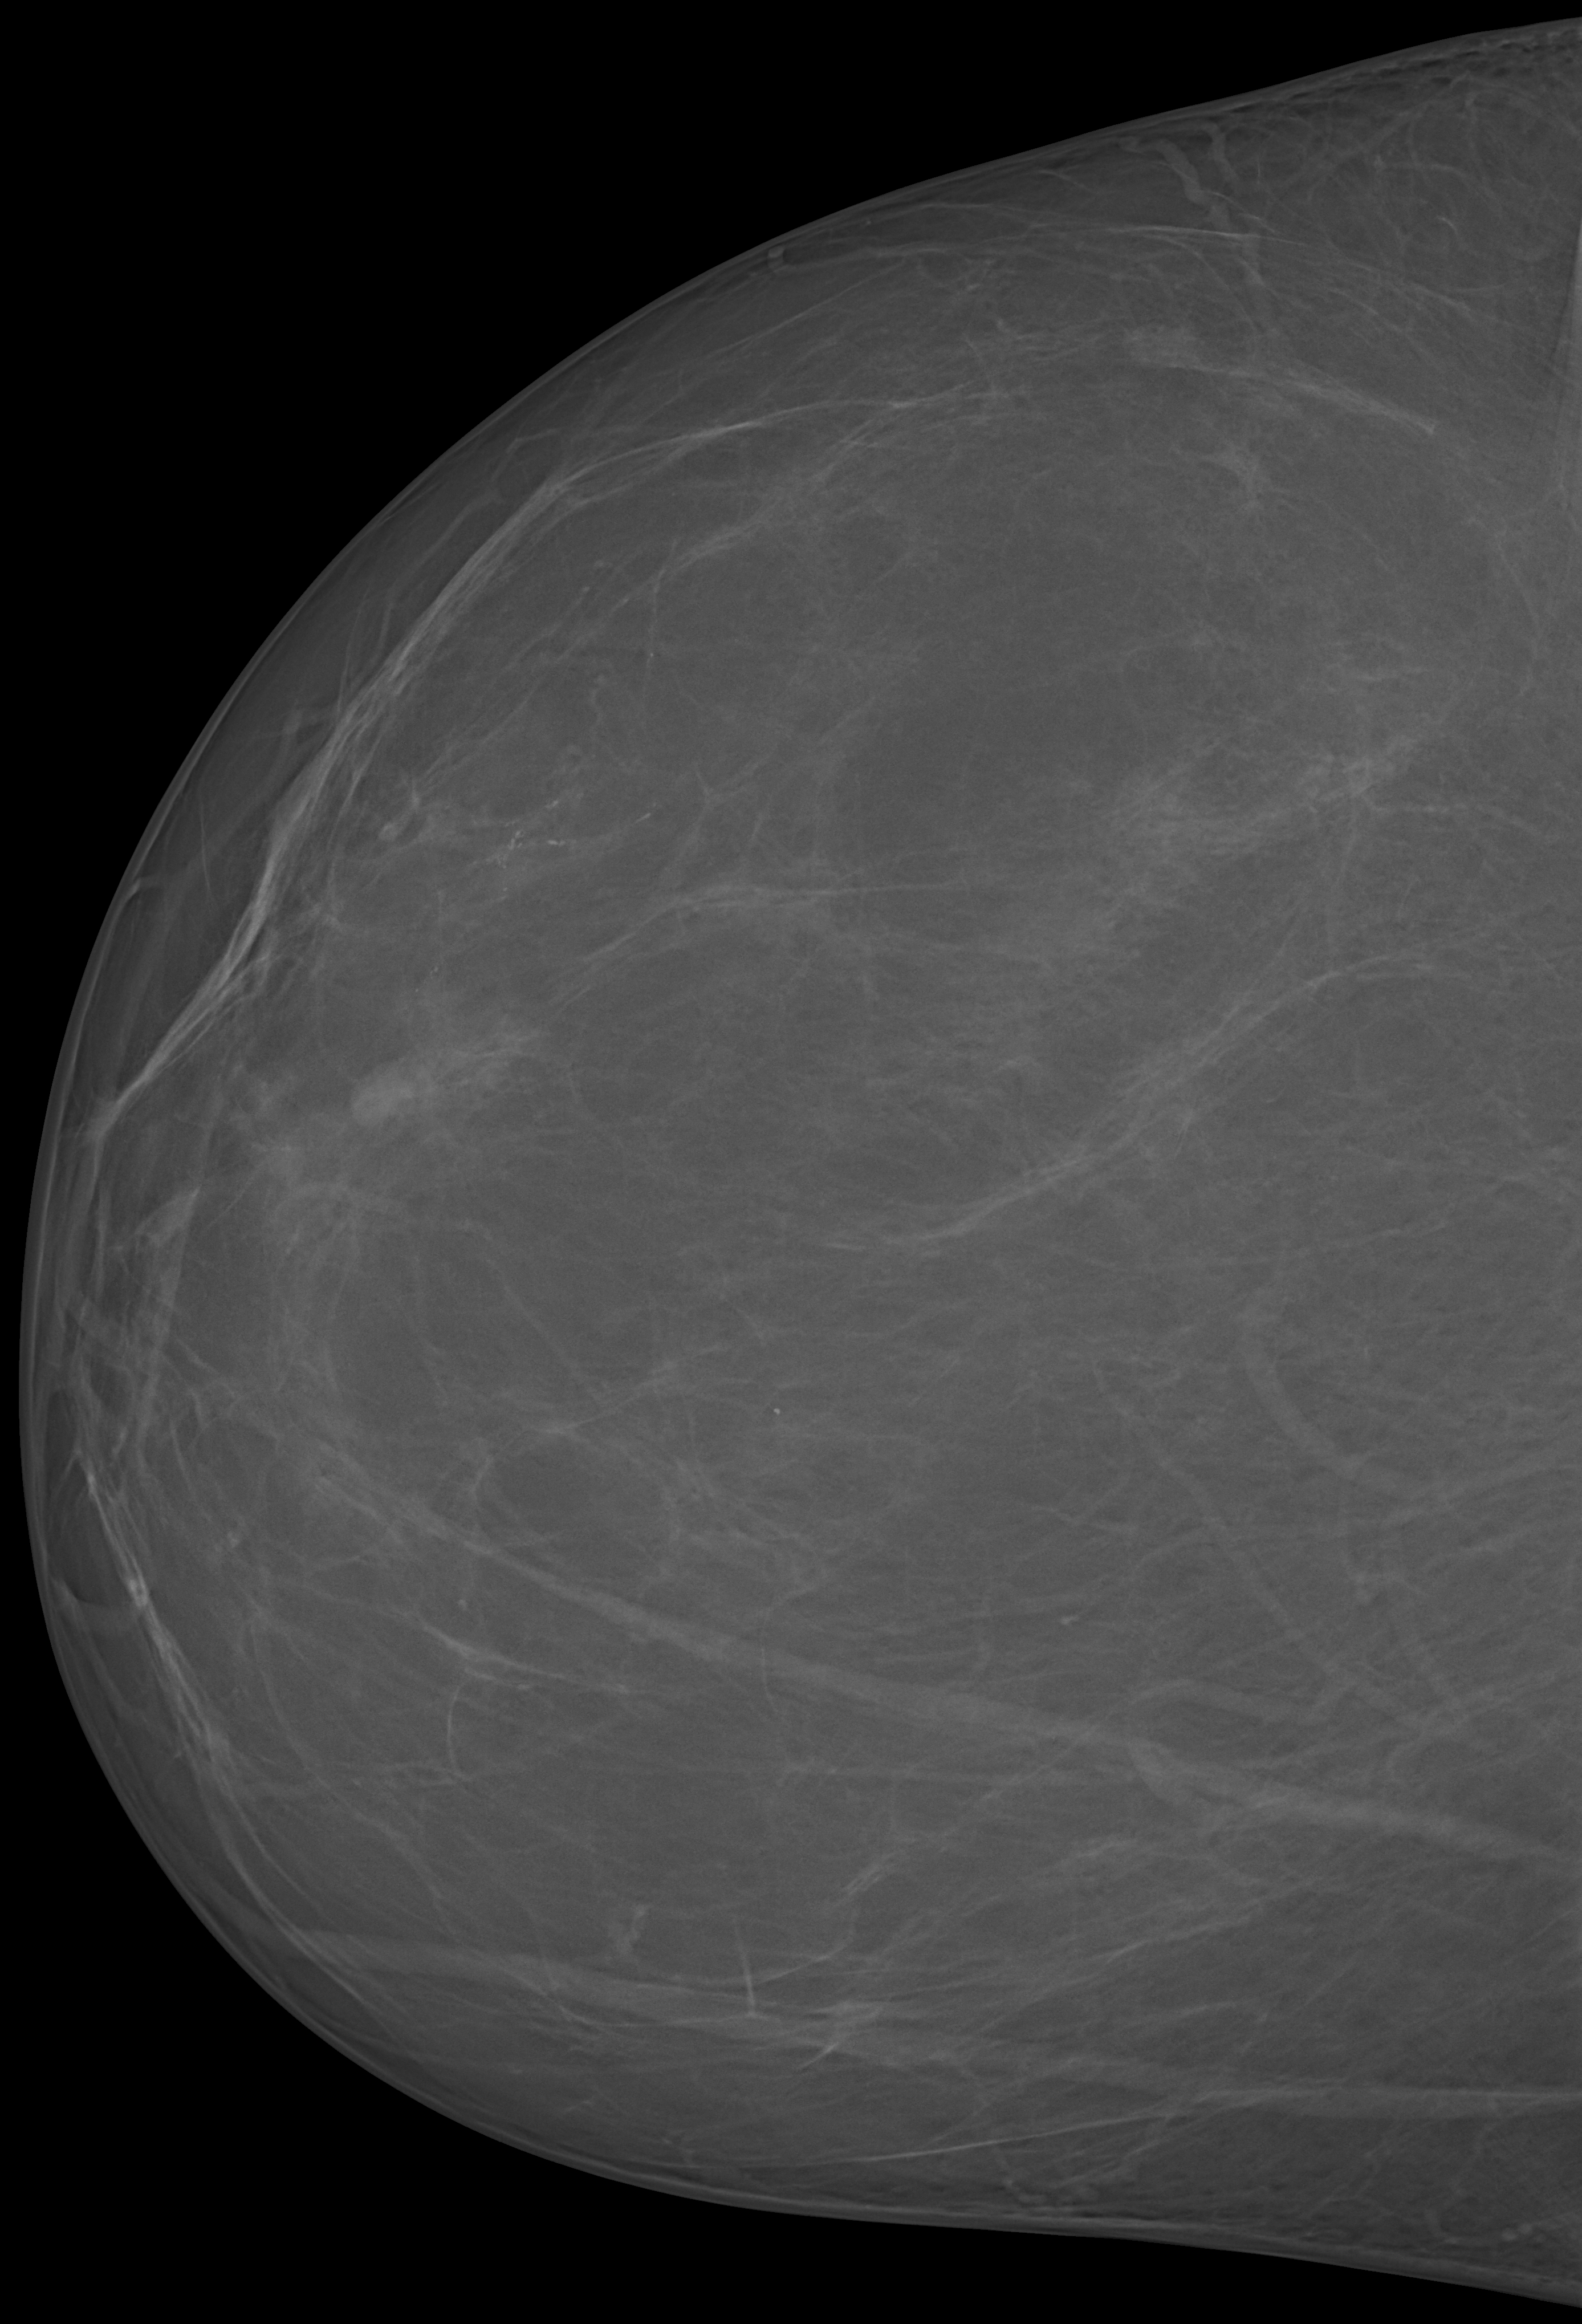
Digital mammography, right breast, craniocaudal projection.
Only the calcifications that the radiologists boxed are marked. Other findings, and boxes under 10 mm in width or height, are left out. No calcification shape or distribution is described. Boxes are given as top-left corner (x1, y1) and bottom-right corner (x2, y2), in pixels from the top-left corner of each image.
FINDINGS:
Calcifications are marked in image 1 (one box): {"x1": 397, "y1": 776, "x2": 604, "y2": 1021}.
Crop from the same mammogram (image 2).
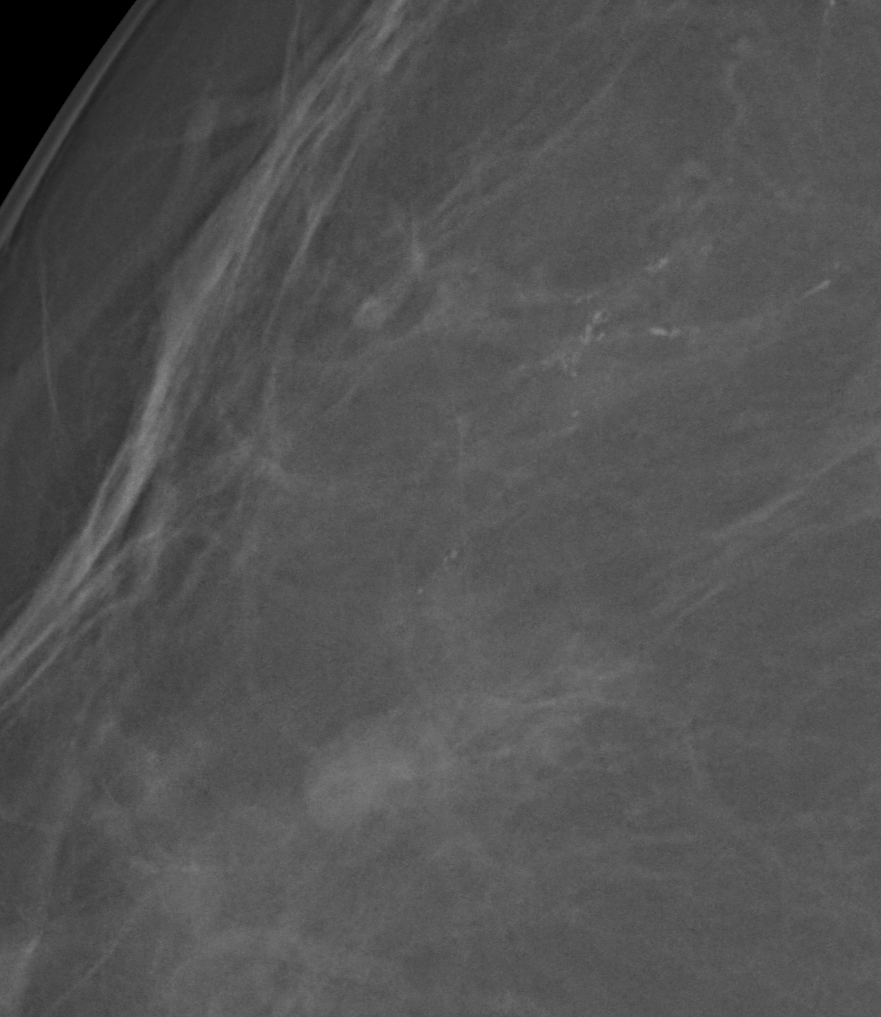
In image 2, the box around the marked calcifications lies at {"x1": 386, "y1": 215, "x2": 748, "y2": 645}.